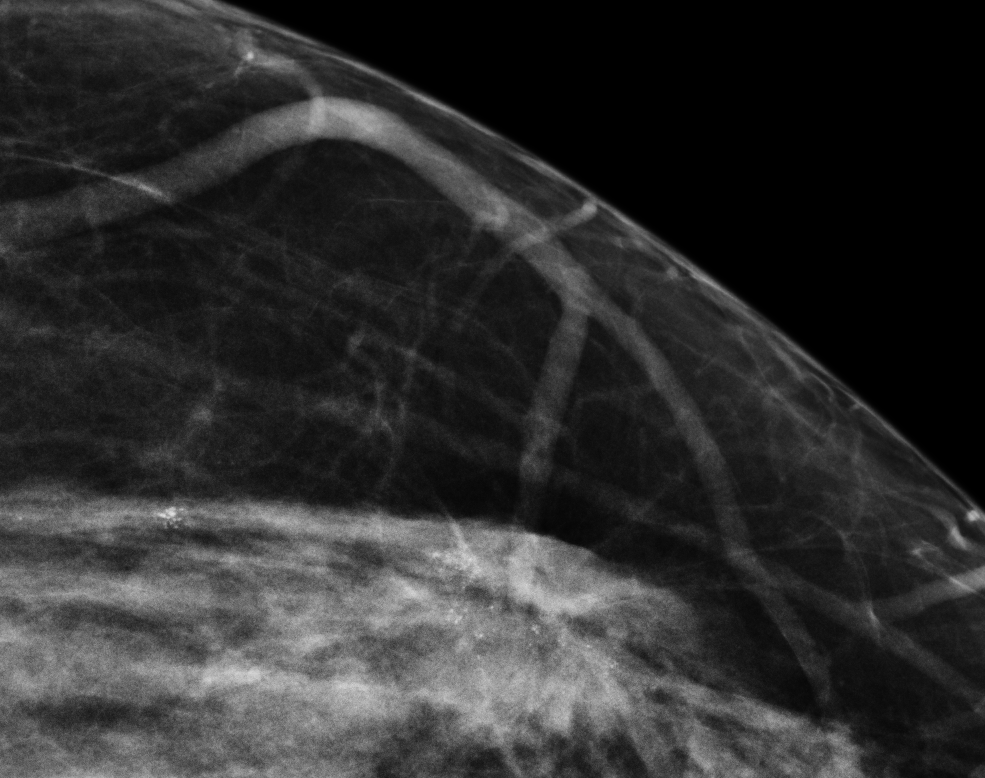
Part of a mammogram, cropped from the full view.
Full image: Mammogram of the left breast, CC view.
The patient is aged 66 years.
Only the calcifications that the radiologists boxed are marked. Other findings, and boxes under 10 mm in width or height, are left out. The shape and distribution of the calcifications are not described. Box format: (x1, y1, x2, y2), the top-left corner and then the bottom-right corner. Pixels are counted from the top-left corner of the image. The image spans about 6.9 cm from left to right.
Marked calcifications: (418, 494, 640, 742)
Box size (width x height): about 16 x 17 mm